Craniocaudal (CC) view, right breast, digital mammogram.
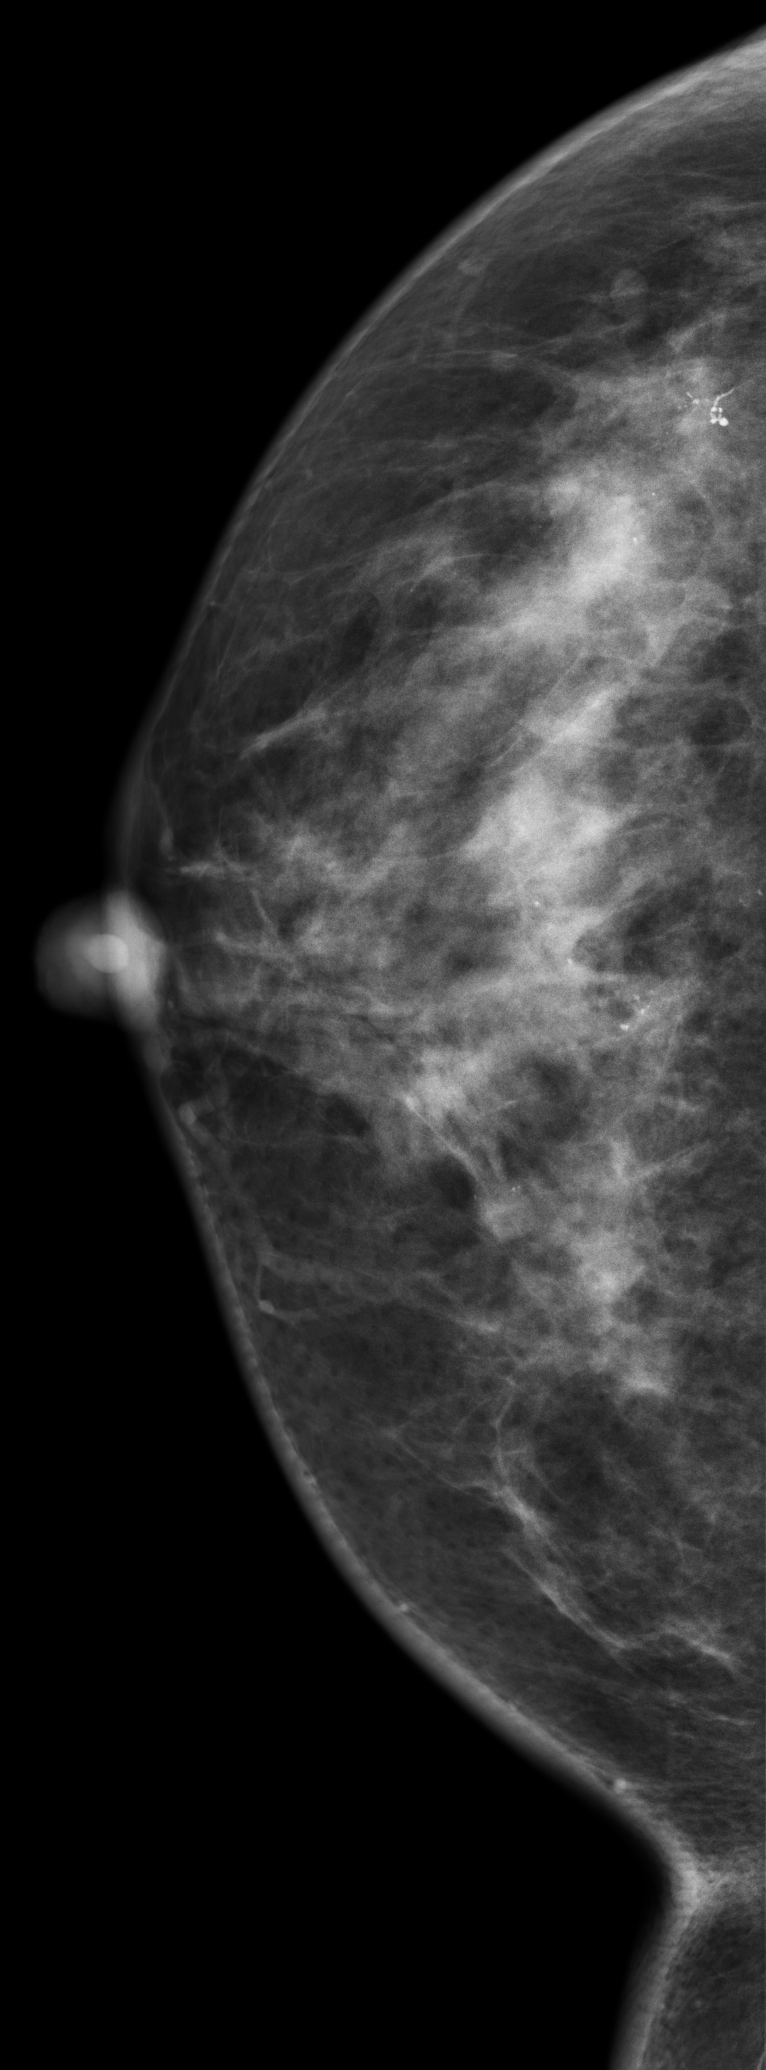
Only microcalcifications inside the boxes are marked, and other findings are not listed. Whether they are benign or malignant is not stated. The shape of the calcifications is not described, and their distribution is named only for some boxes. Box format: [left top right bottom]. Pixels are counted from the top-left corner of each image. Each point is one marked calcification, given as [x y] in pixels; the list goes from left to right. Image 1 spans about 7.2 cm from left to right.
The radiologists marked microcalcifications in image 1: [523 878 759 1058] and [608 370 753 555].
The boxes measure about 22 x 17 mm and 14 x 17 mm (width x height).
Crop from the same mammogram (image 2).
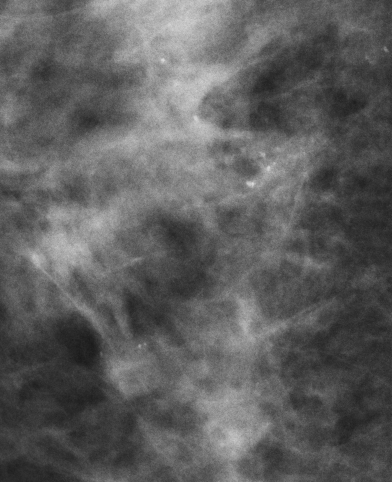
Within this crop (image 2) the box around the marked calcifications lies at [149 35 385 215].
Individual microcalcifications marked in image 2 (6): [162 60], [195 118], [252 184], [263 154], [268 168], [366 57].
Image 2 contains the first of the boxes listed for image 1.
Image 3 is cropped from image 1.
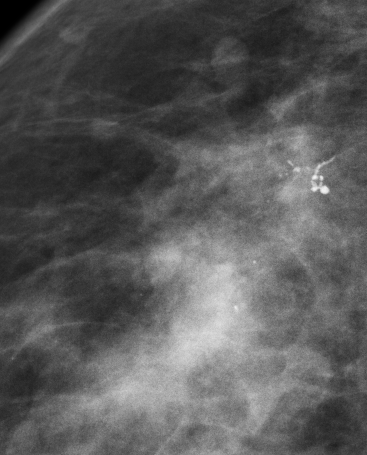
The marked calcifications lie within [209 138 354 323] in image 3.
12 individual microcalcifications are marked in image 3: [235 307], [254 262], [268 201], [280 175], [286 174], [289 161], [297 169], [314 177], [314 188], [319 166], [321 177], [324 190].
Image 3 contains the second of the boxes listed for image 1.